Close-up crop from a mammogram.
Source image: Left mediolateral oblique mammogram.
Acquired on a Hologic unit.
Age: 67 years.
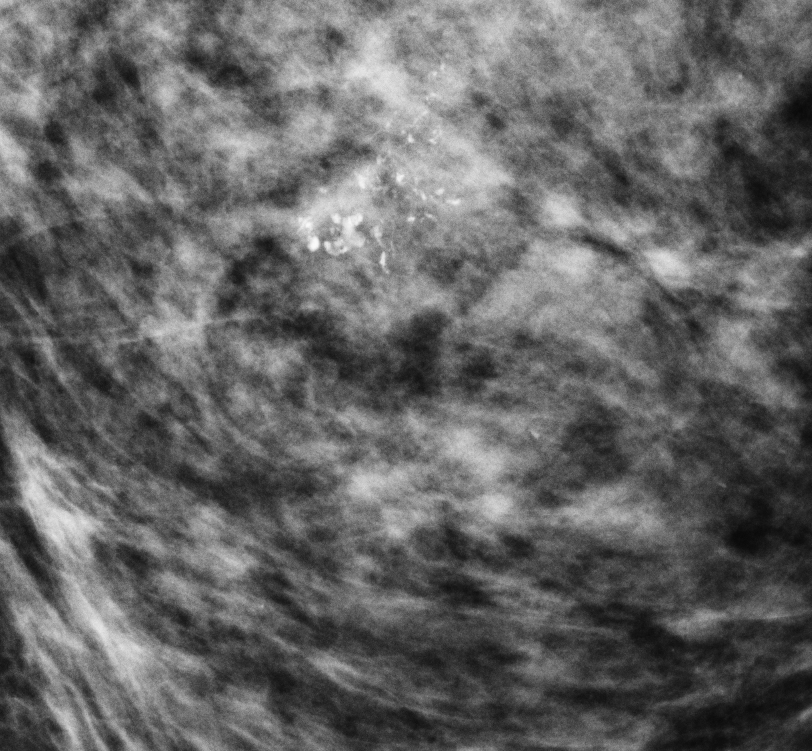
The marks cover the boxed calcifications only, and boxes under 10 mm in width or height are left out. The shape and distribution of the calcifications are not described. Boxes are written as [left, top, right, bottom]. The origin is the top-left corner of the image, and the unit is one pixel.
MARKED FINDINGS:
Marked: calcifications, at [274, 53, 479, 288].